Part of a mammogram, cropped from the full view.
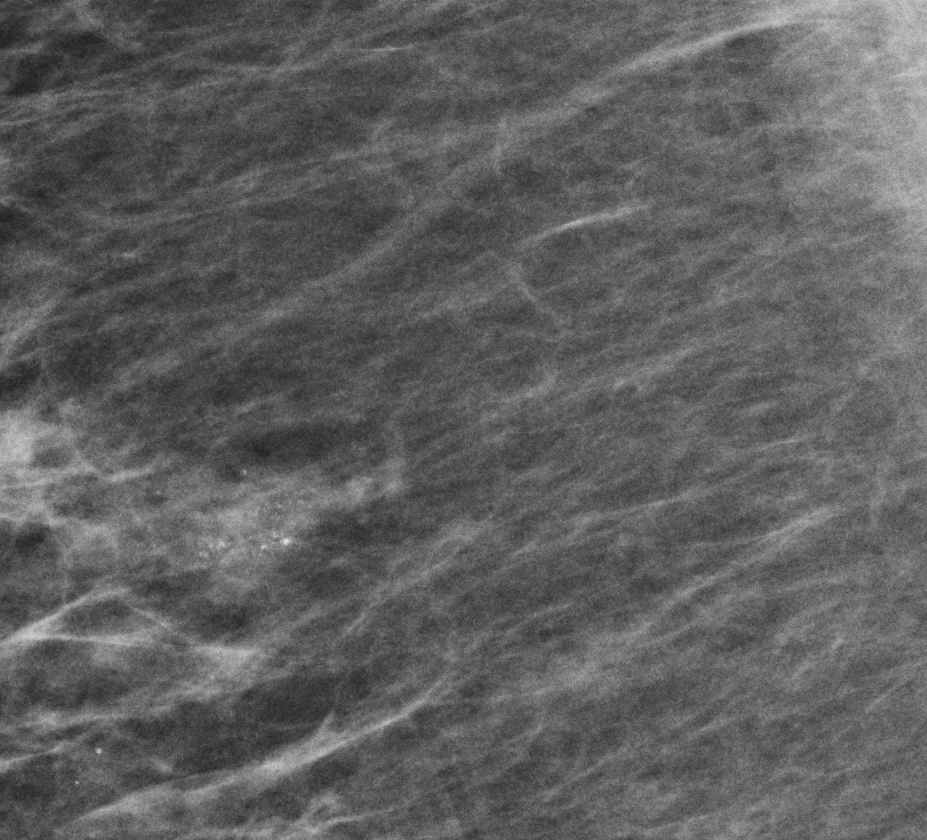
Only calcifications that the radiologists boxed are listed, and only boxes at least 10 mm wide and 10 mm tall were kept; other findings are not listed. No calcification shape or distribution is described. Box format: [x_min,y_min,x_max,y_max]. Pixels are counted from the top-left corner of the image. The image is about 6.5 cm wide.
Microcalcifications are marked (one box): [140,432,366,633].
The box measures about 16 x 14 mm (width x height).